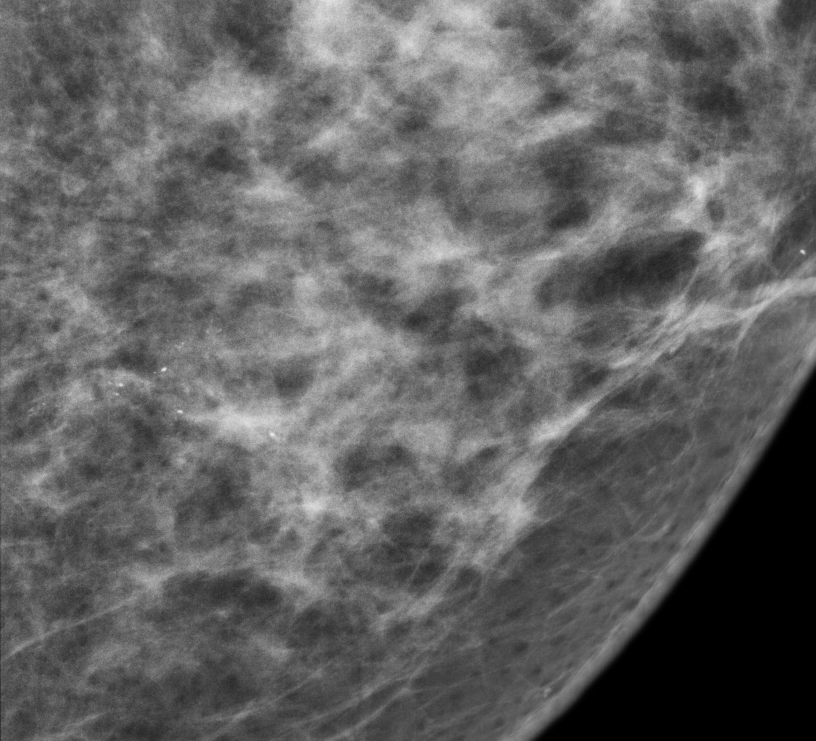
Cropped detail of a digital mammogram.
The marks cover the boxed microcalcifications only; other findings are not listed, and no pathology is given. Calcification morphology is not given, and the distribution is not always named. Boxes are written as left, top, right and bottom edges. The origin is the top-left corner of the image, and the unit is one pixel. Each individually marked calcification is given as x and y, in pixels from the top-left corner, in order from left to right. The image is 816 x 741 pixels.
In the image, one box marks microcalcifications, at (left=1, top=302, right=320, bottom=477).
The radiologists marked 14 calcifications individually, at (x=31, y=410), (x=43, y=403), (x=56, y=405), (x=65, y=410), (x=90, y=398), (x=116, y=394), (x=120, y=384), (x=154, y=372), (x=164, y=369), (x=180, y=411), (x=182, y=343), (x=207, y=331), (x=211, y=320), (x=220, y=329).